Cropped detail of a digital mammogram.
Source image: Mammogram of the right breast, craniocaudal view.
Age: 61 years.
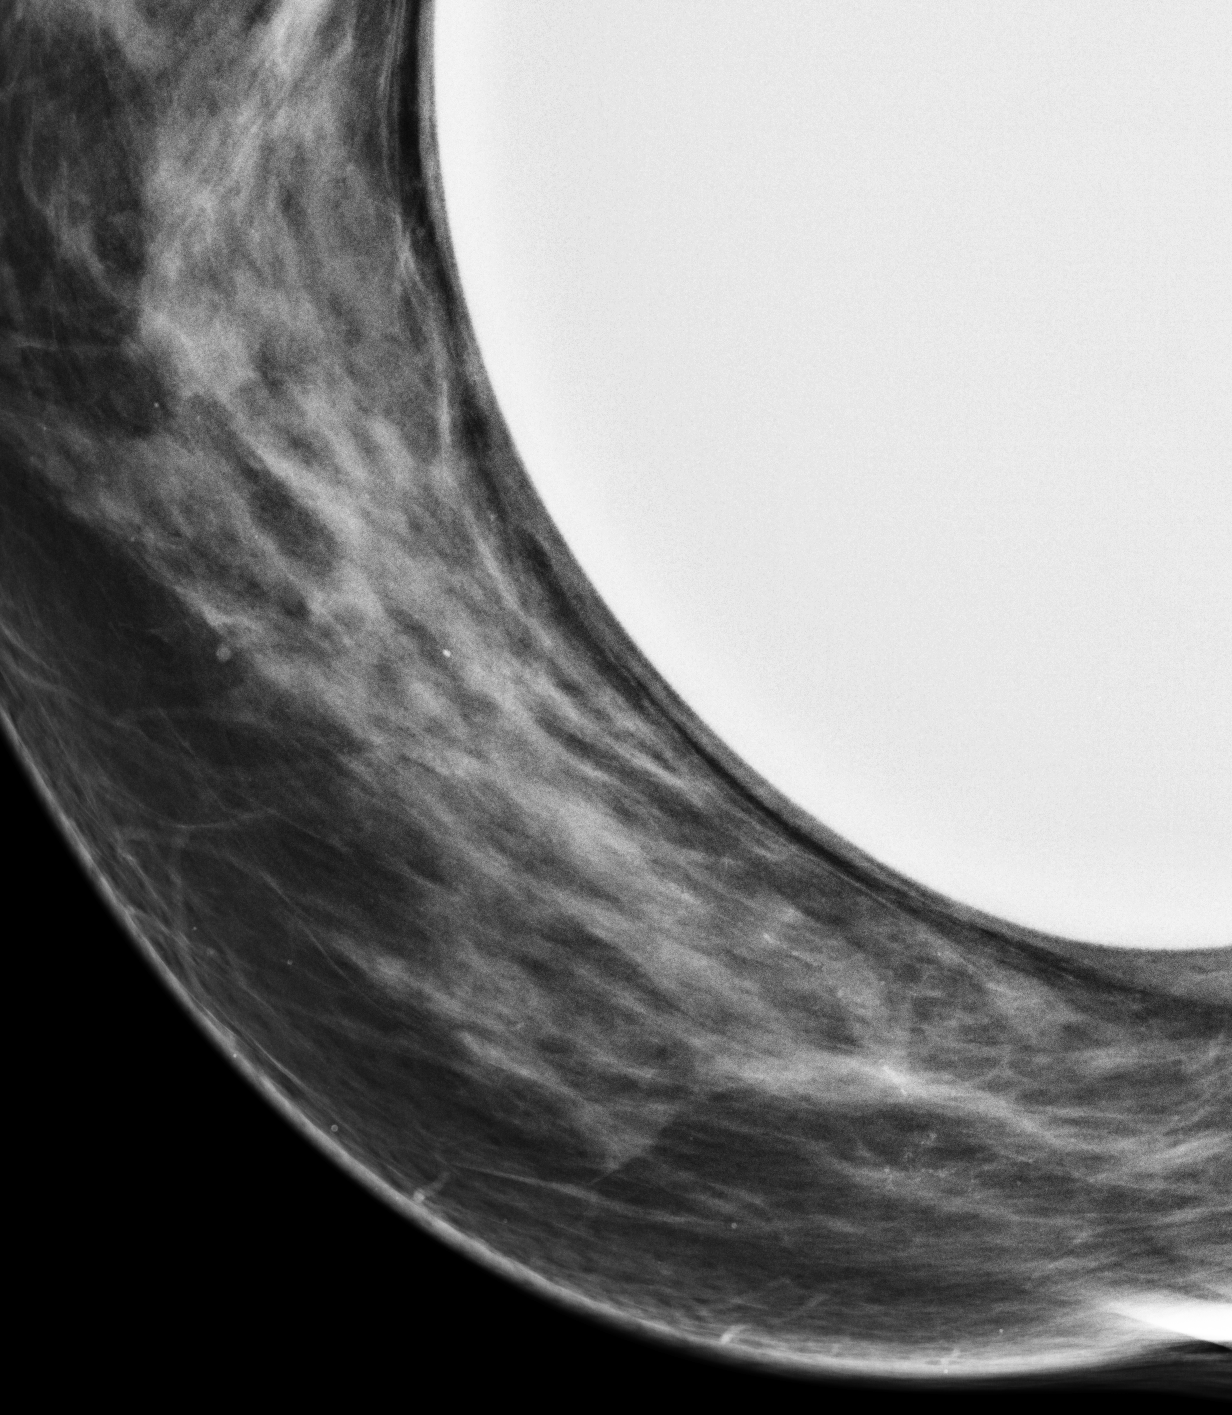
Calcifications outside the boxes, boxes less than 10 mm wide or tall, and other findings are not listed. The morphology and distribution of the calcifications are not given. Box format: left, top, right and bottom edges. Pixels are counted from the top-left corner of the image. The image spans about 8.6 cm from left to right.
Marked calcifications: {"left": 634, "top": 865, "right": 1097, "bottom": 1243}
Box size (width x height): about 32 x 26 mm